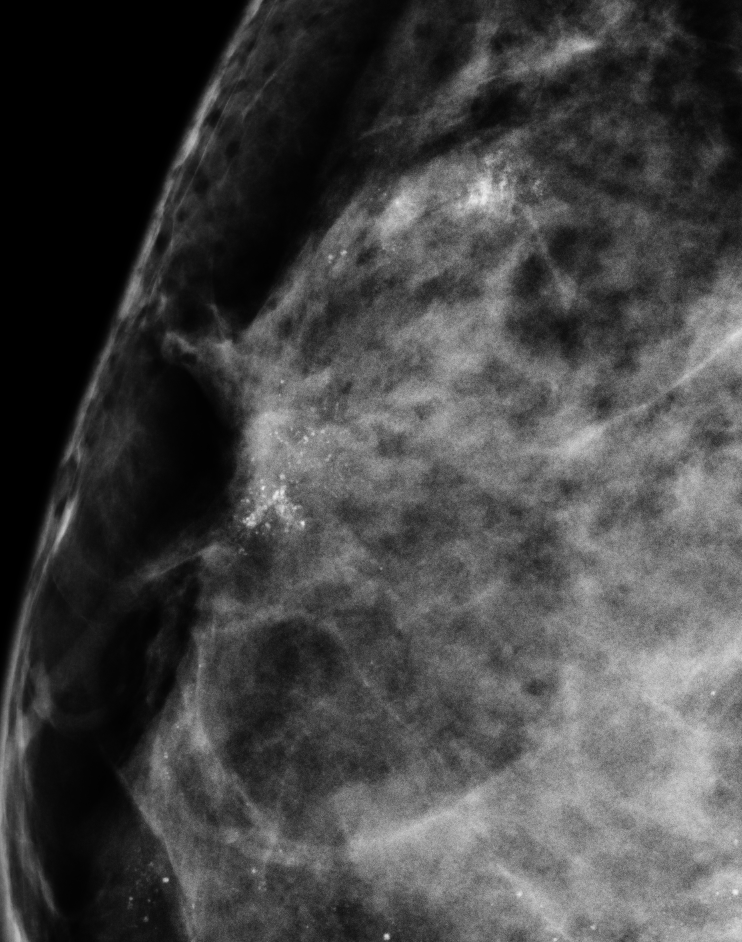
Cropped detail of a digital mammogram.
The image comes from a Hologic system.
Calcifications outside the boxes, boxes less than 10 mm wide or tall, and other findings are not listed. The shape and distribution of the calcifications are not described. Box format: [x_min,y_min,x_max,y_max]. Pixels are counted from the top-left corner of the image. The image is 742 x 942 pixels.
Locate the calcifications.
Marked: calcifications, at [191,386,368,545].